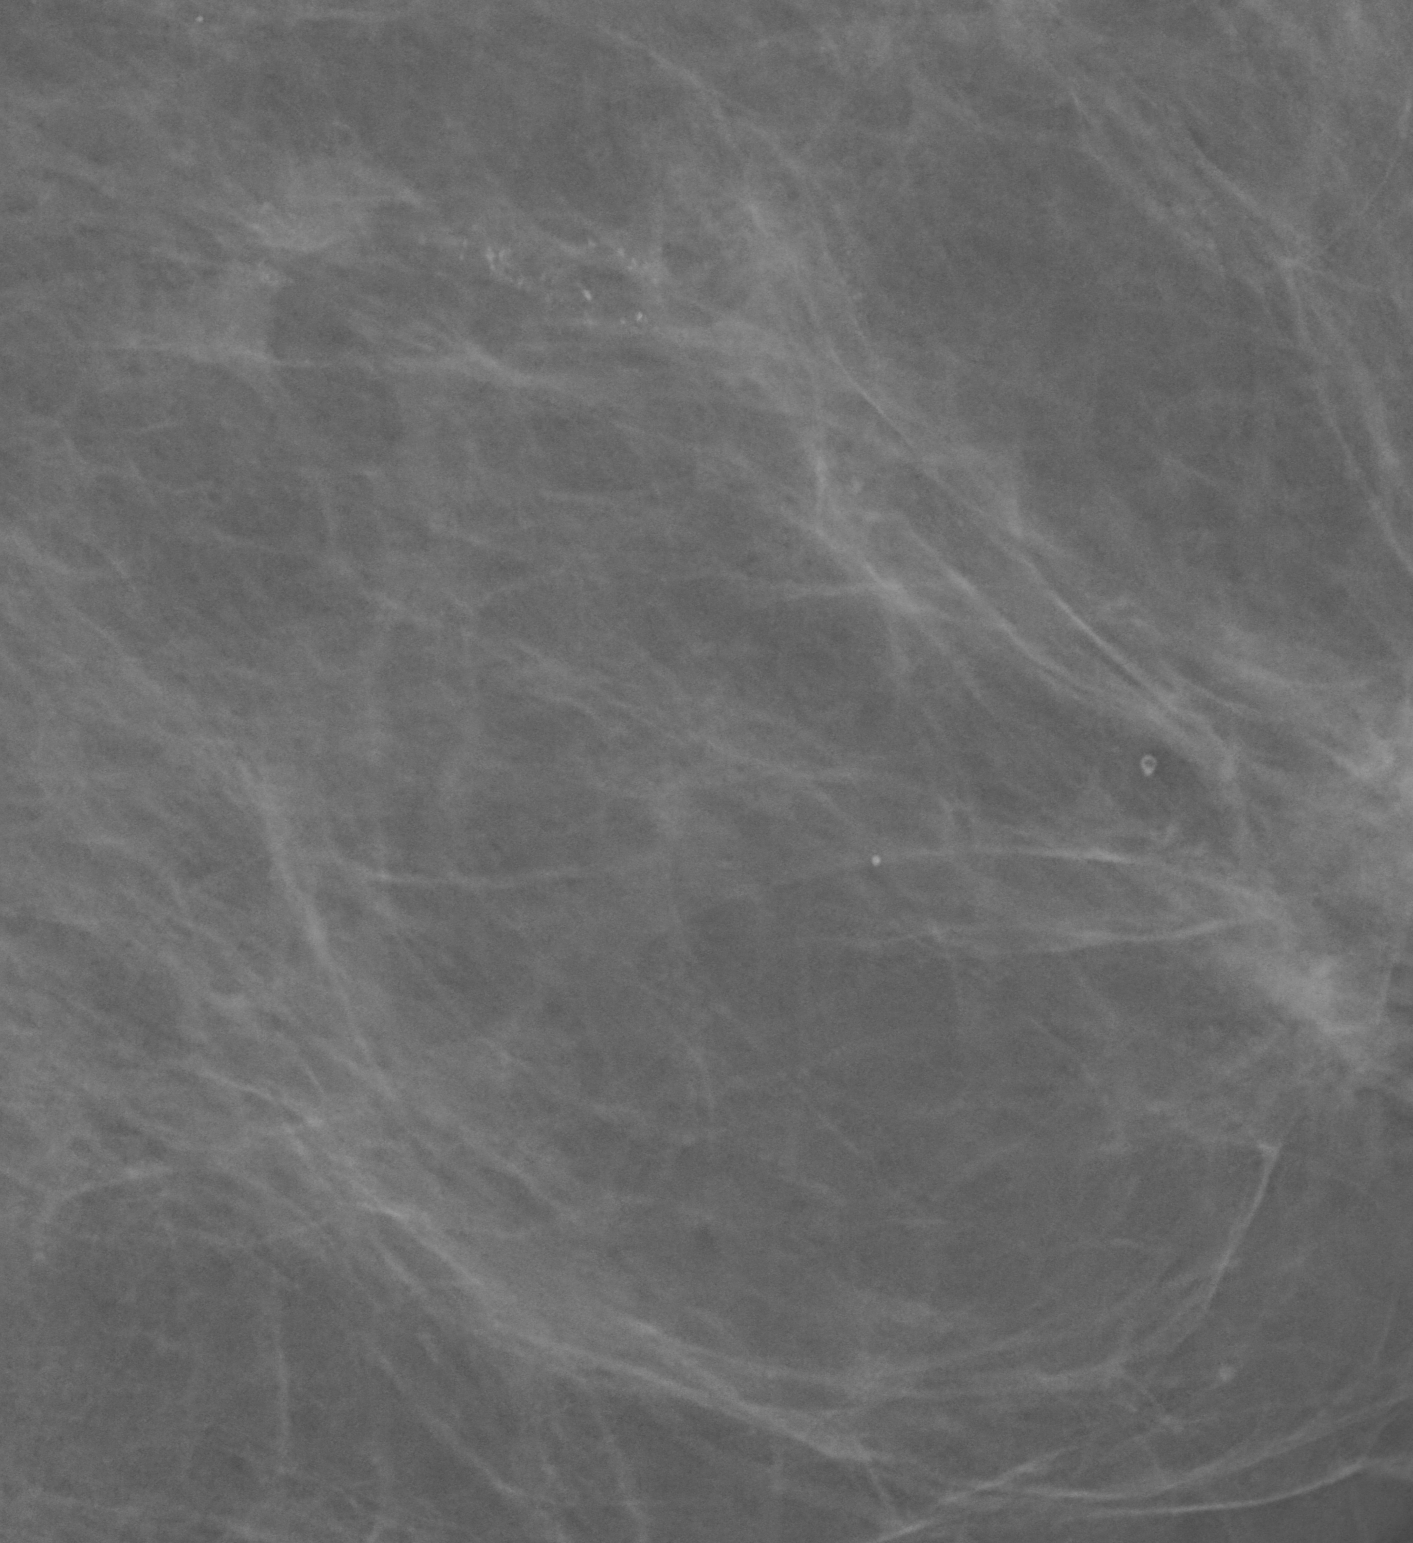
Part of a mammogram, cropped from the full view.
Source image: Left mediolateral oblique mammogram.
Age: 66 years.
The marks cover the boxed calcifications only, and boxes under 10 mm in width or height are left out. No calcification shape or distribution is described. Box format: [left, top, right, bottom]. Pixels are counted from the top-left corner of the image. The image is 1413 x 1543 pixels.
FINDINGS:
In the image, one box marks microcalcifications, at [223, 160, 694, 386].